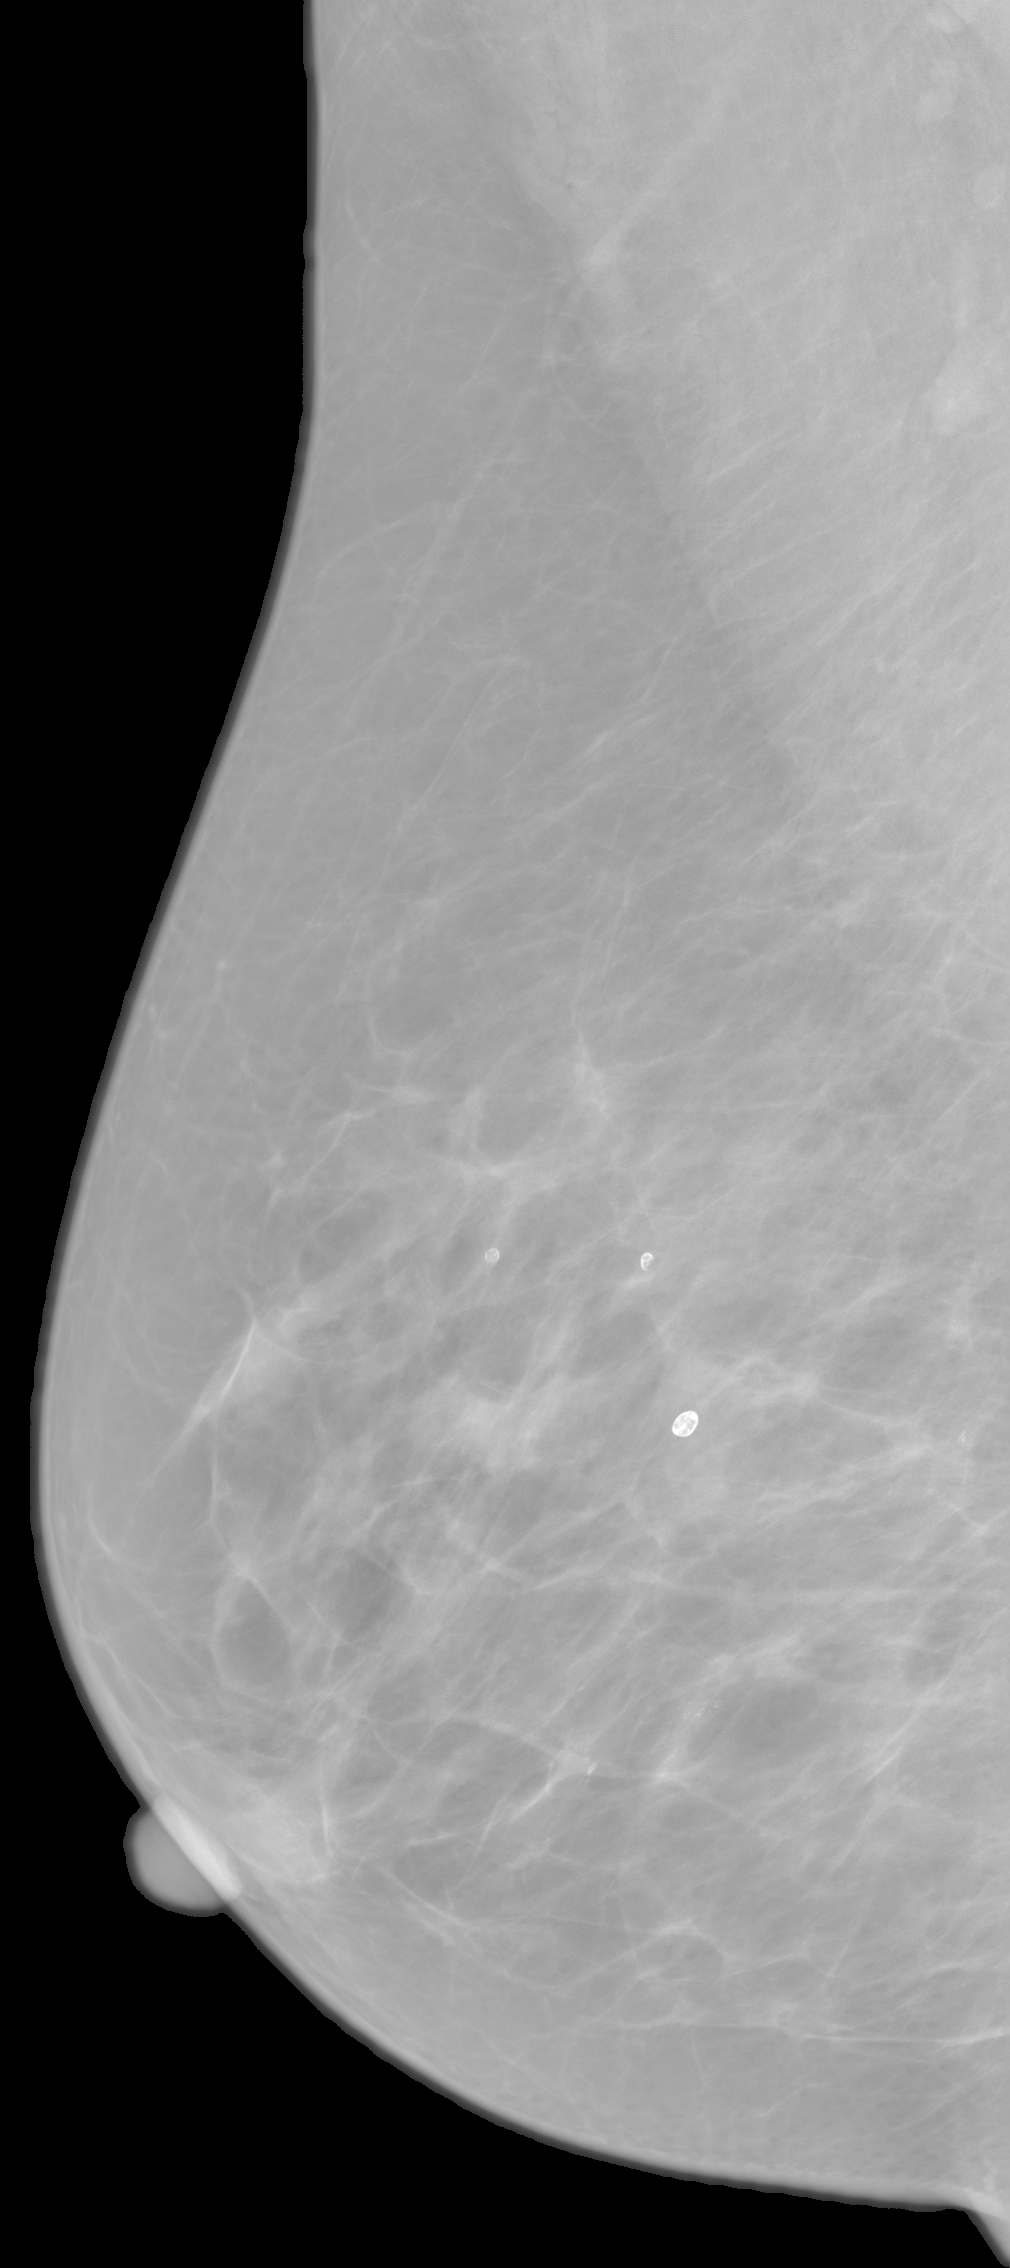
Examination: mammography. Right breast, mediolateral oblique view.
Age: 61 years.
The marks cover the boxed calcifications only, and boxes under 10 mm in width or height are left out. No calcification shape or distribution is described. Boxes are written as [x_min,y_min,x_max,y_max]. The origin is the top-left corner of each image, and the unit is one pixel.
{"image": 1, "finding": "microcalcifications", "boxes": [[475,1678,775,1860]]}
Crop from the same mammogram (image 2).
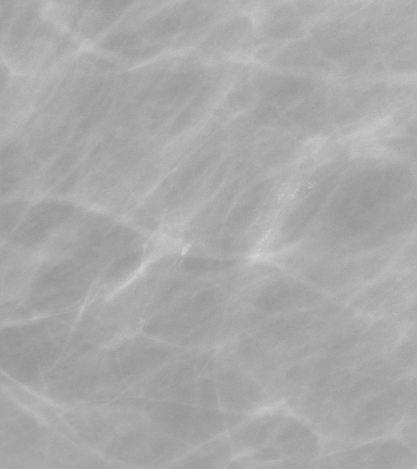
{"image": 2, "finding": "microcalcifications", "boxes": [[69,159,369,341]]}